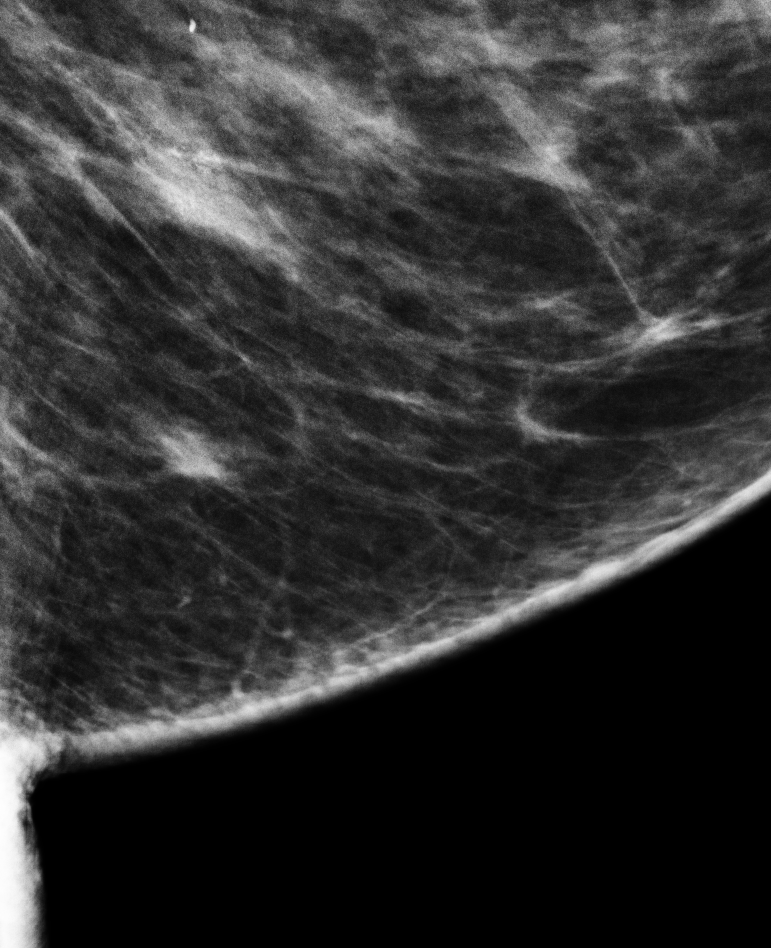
This image is cropped from a mammogram.
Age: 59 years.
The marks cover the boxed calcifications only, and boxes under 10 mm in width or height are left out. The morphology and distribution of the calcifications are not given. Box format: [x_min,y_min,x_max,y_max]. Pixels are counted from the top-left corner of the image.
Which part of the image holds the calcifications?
In the image, one box marks calcifications, at [101,80,270,243].